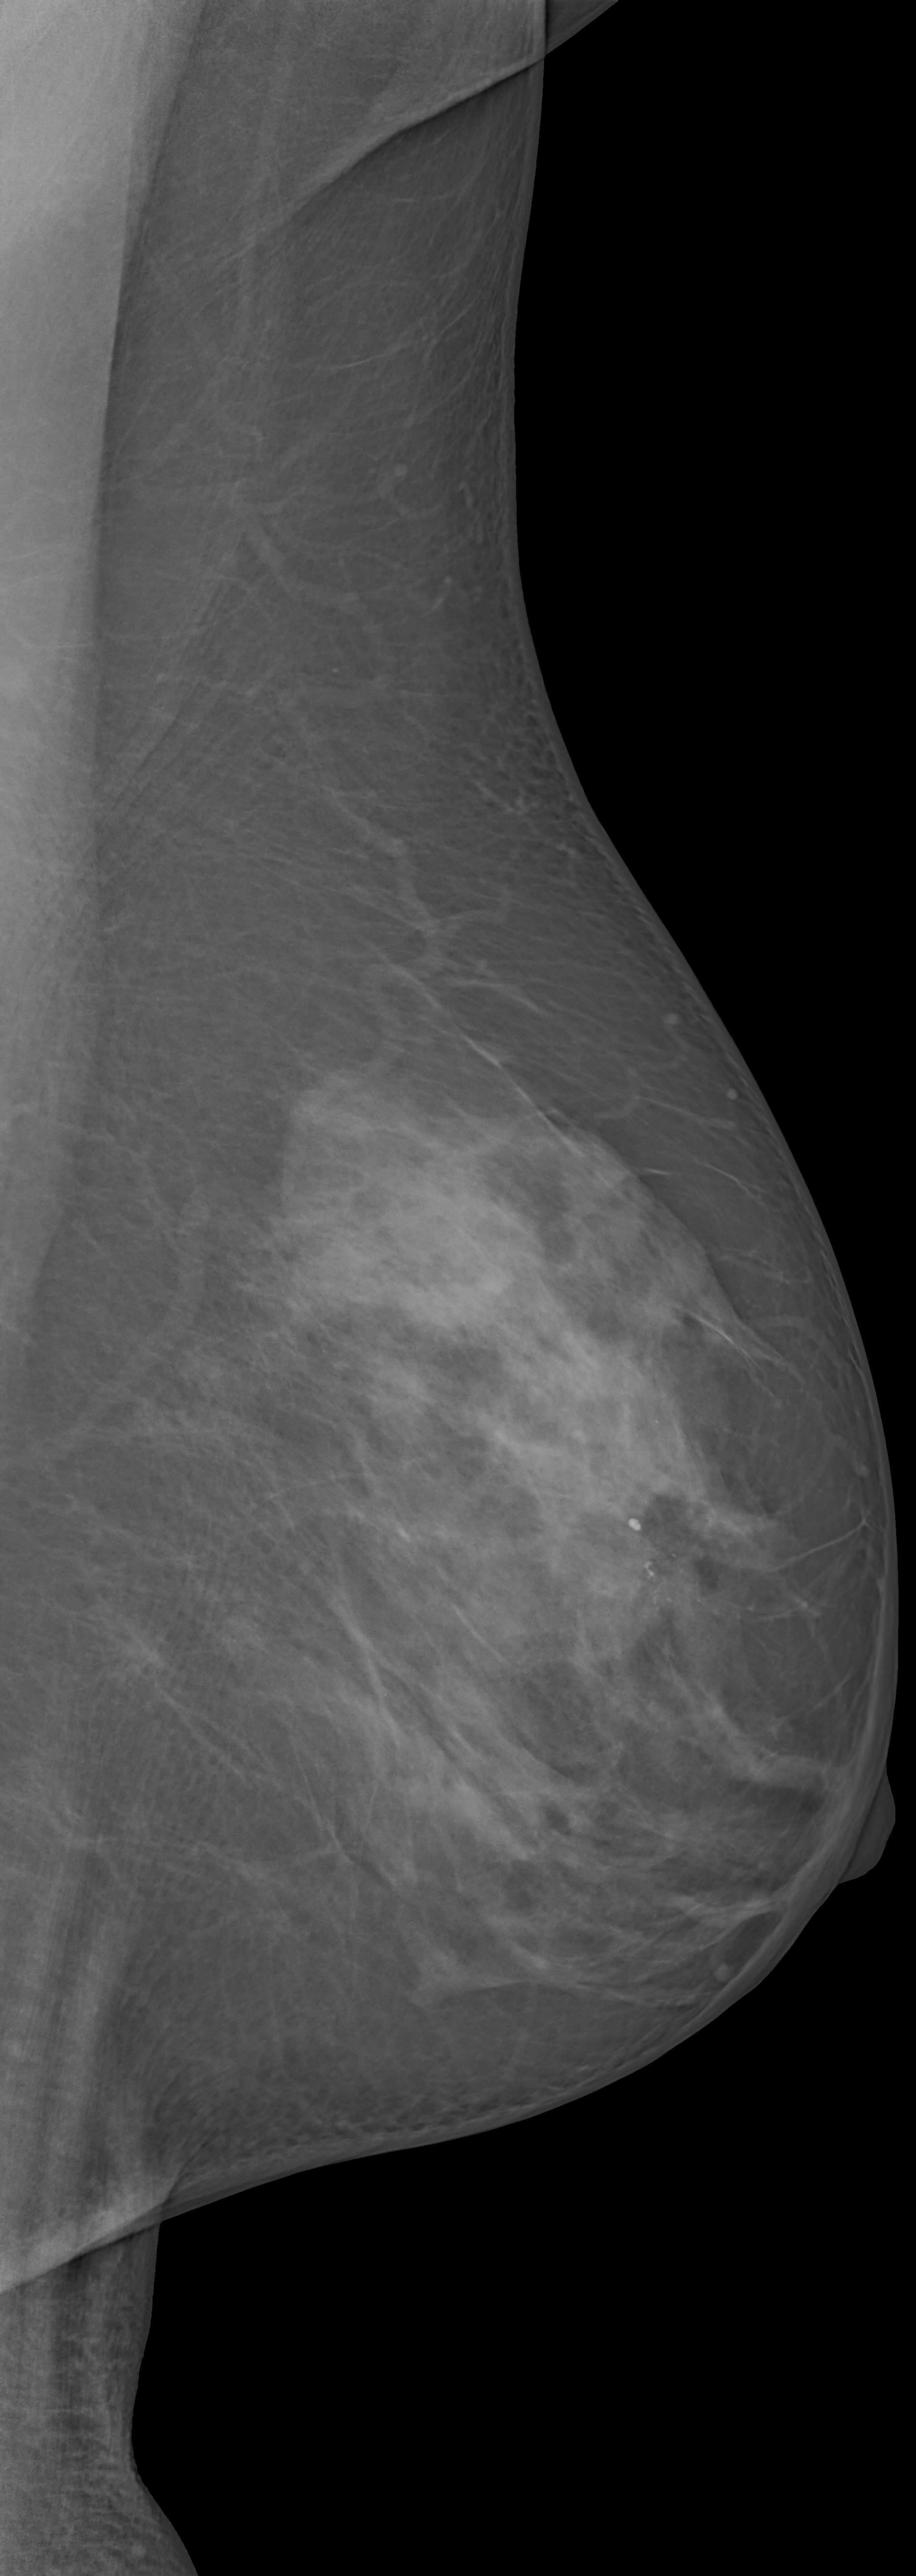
Left mediolateral oblique mammogram.
Mammography unit: Philips.
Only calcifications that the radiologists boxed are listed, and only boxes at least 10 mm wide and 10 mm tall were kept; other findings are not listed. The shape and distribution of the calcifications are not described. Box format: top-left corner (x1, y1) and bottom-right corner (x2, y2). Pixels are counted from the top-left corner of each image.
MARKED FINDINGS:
Marked in image 1: microcalcifications, at (x1=590, y1=1526, x2=768, y2=1628).
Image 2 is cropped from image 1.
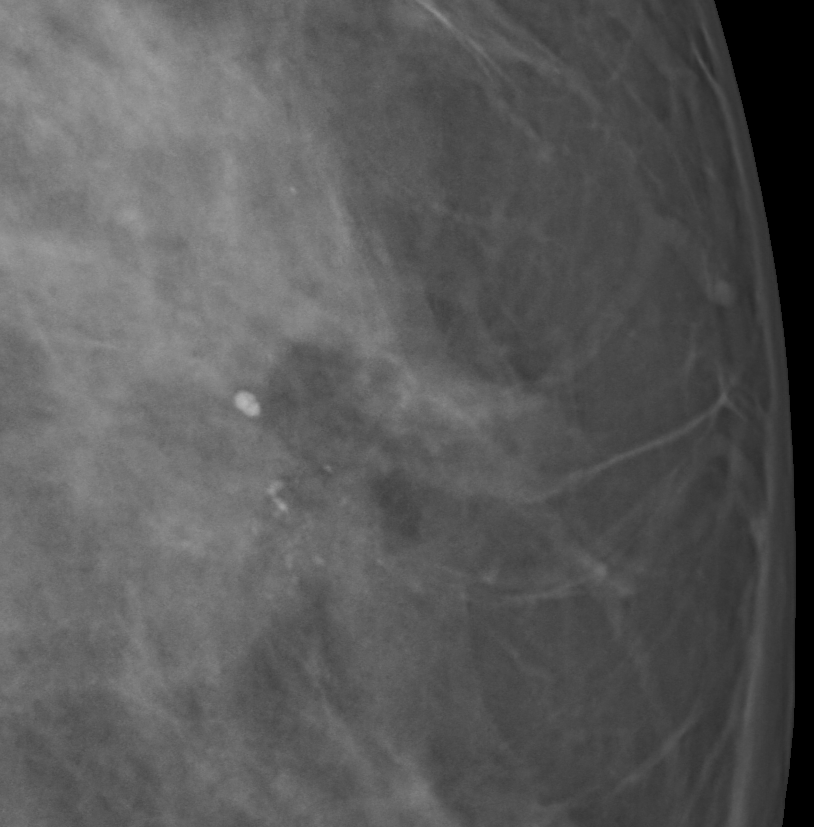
The radiologists marked microcalcifications in image 2: (x1=154, y1=408, x2=524, y2=619).